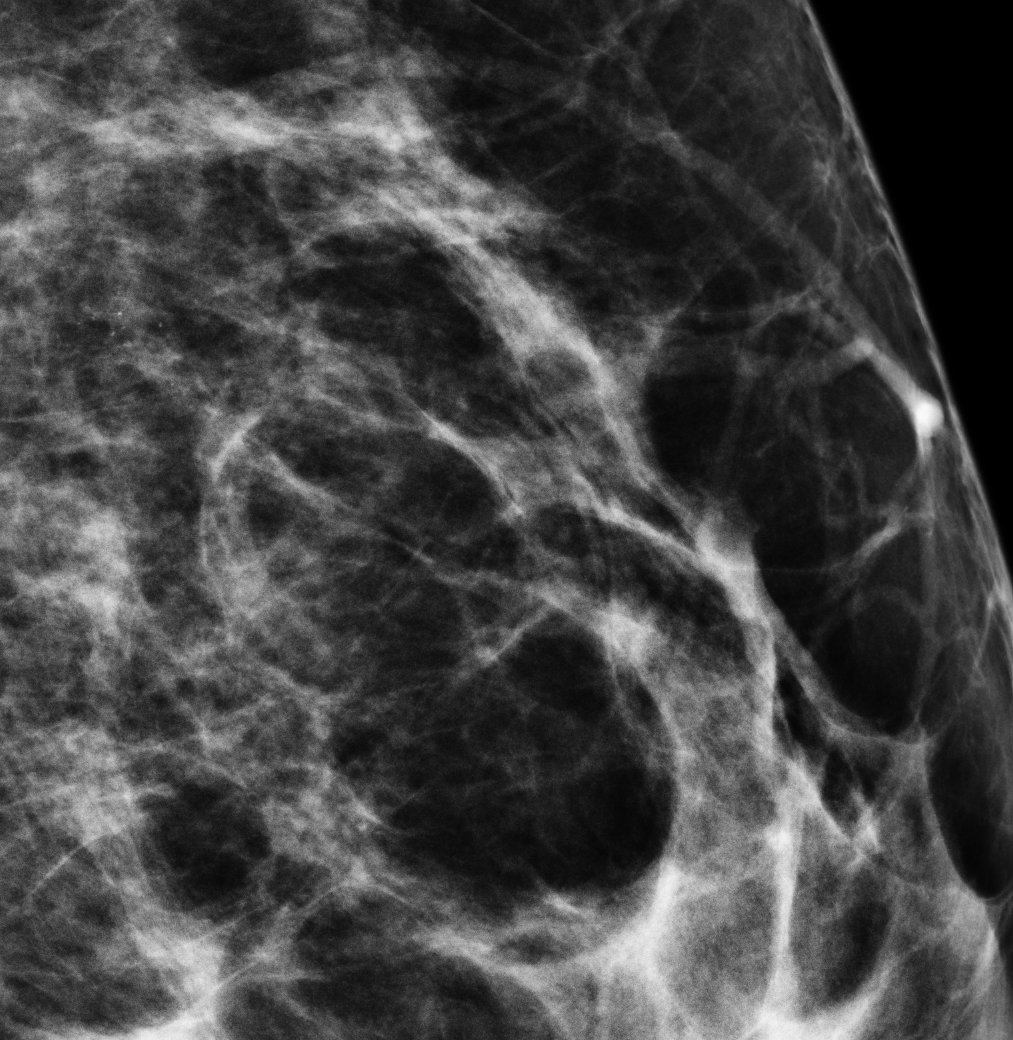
Part of a mammogram, cropped from the full view.
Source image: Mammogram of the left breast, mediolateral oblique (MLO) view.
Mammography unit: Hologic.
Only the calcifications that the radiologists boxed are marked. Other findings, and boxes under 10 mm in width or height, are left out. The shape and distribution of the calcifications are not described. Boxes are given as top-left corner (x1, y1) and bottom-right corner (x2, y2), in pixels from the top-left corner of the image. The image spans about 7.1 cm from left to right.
Marked microcalcifications: (x1=55, y1=268, x2=362, y2=530)
Box size (width x height): about 21 x 18 mm